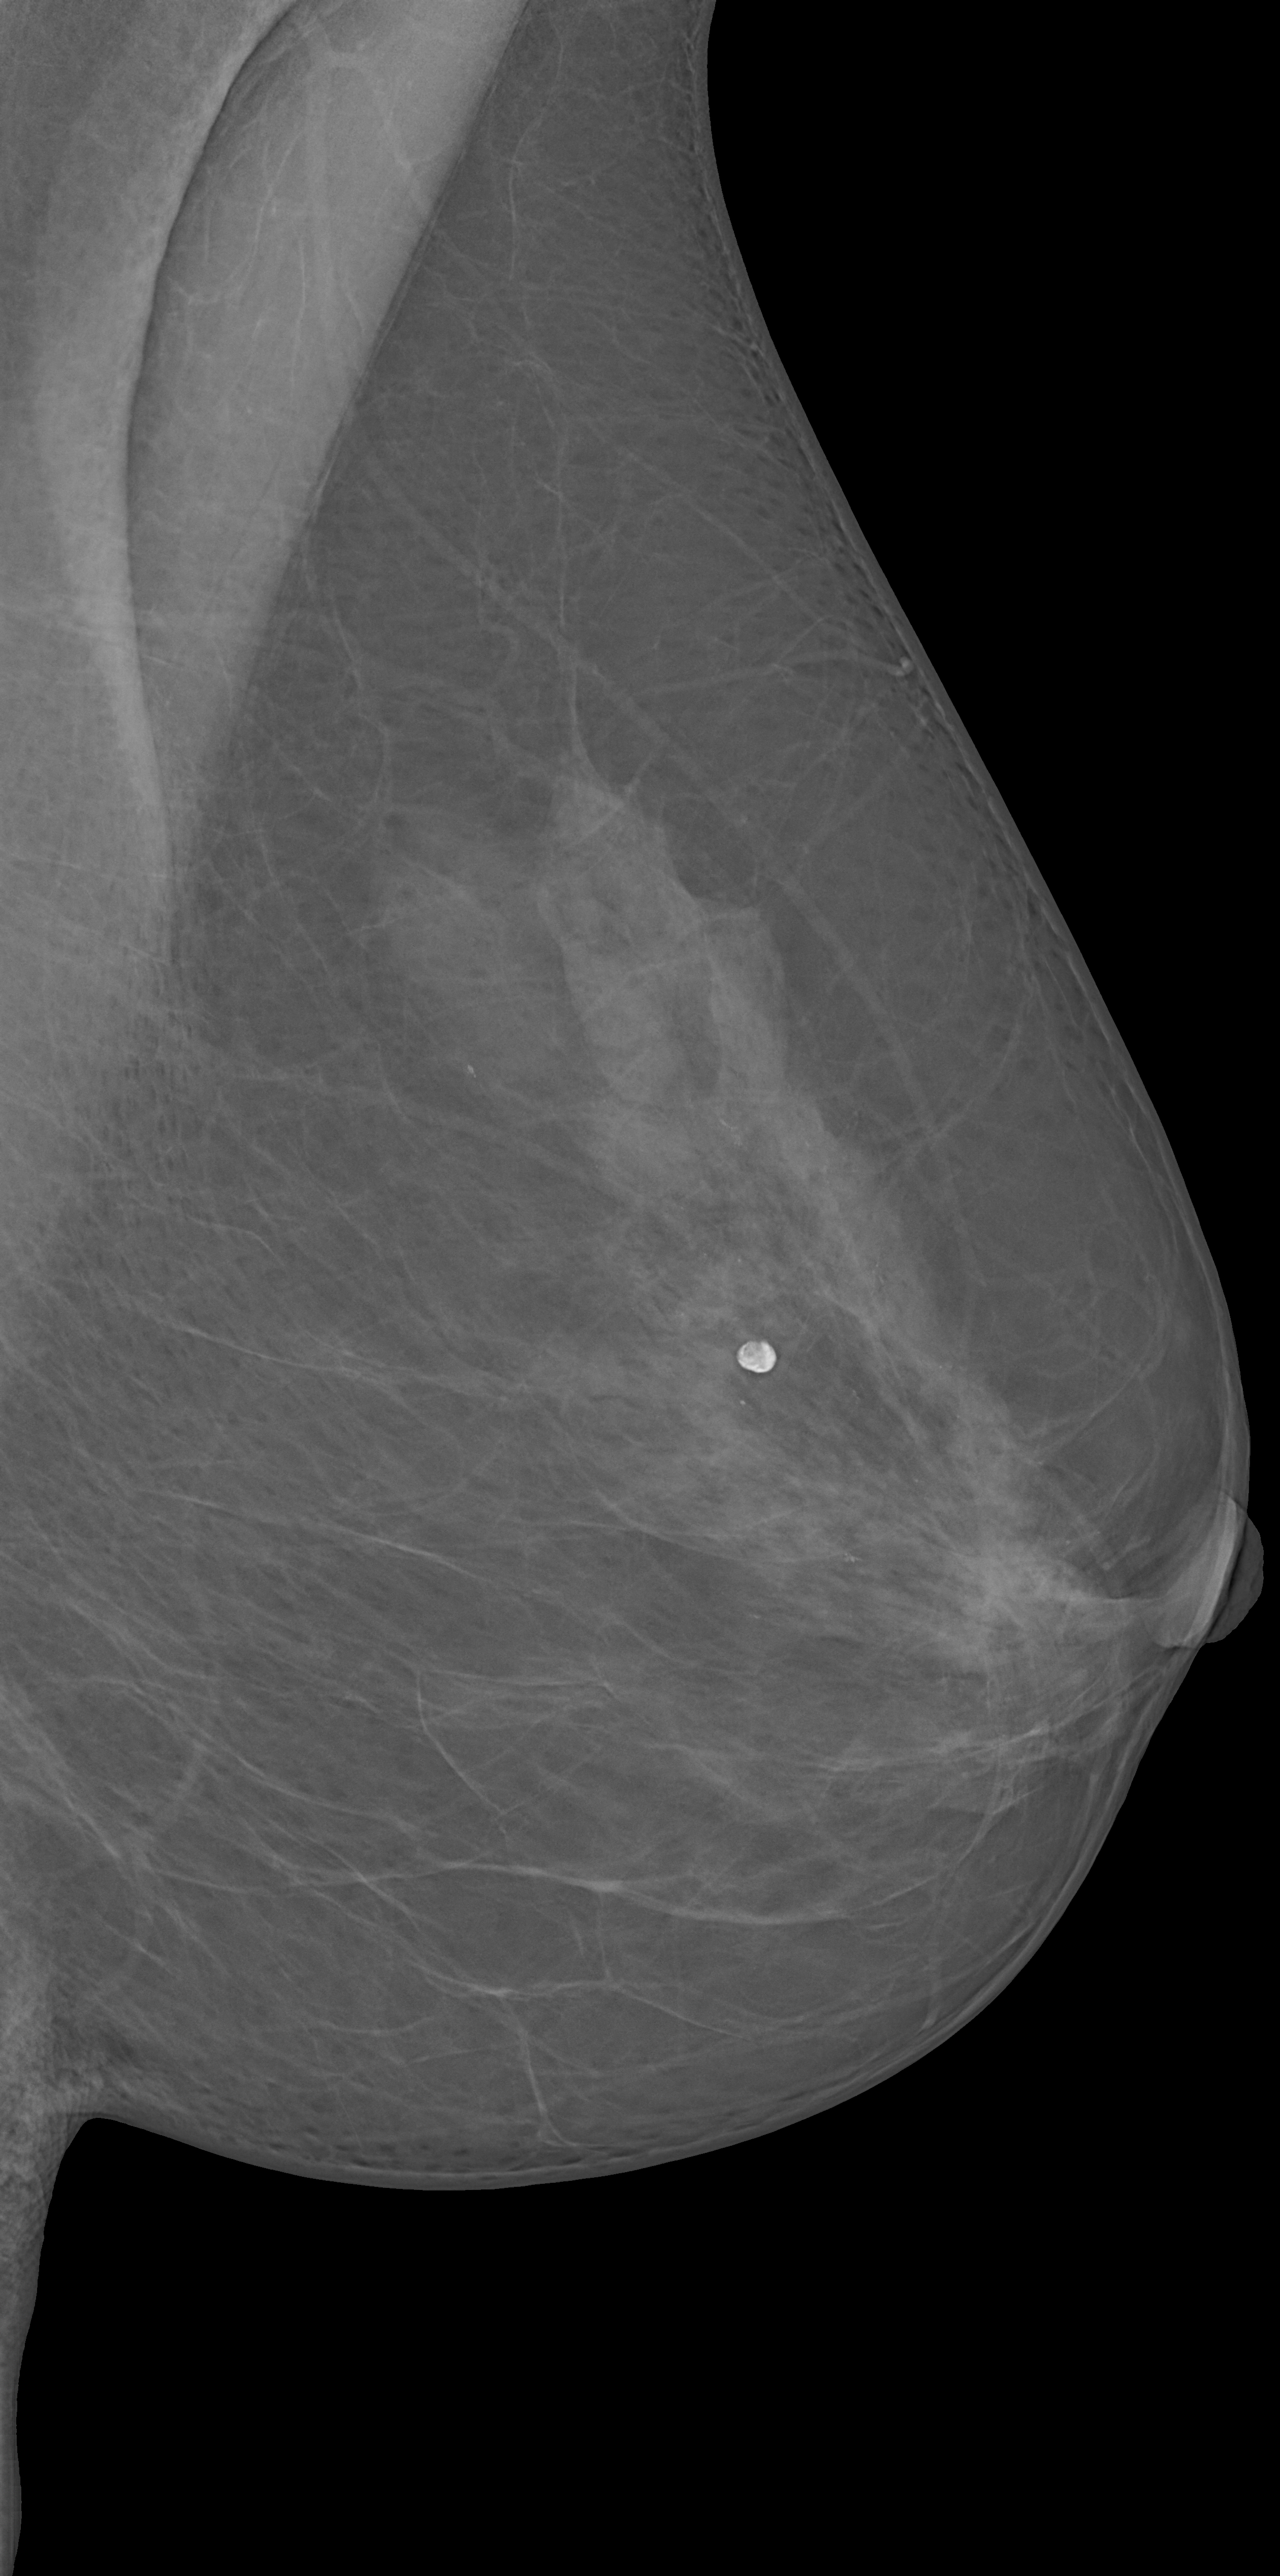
Examination: mammography. Left breast, mediolateral oblique (MLO) view.
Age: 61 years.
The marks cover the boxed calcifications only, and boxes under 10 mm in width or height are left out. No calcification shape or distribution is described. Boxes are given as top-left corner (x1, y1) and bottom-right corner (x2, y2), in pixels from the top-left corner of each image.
In image 1, one box marks microcalcifications, at {"x1": 688, "y1": 1096, "x2": 909, "y2": 1468}.
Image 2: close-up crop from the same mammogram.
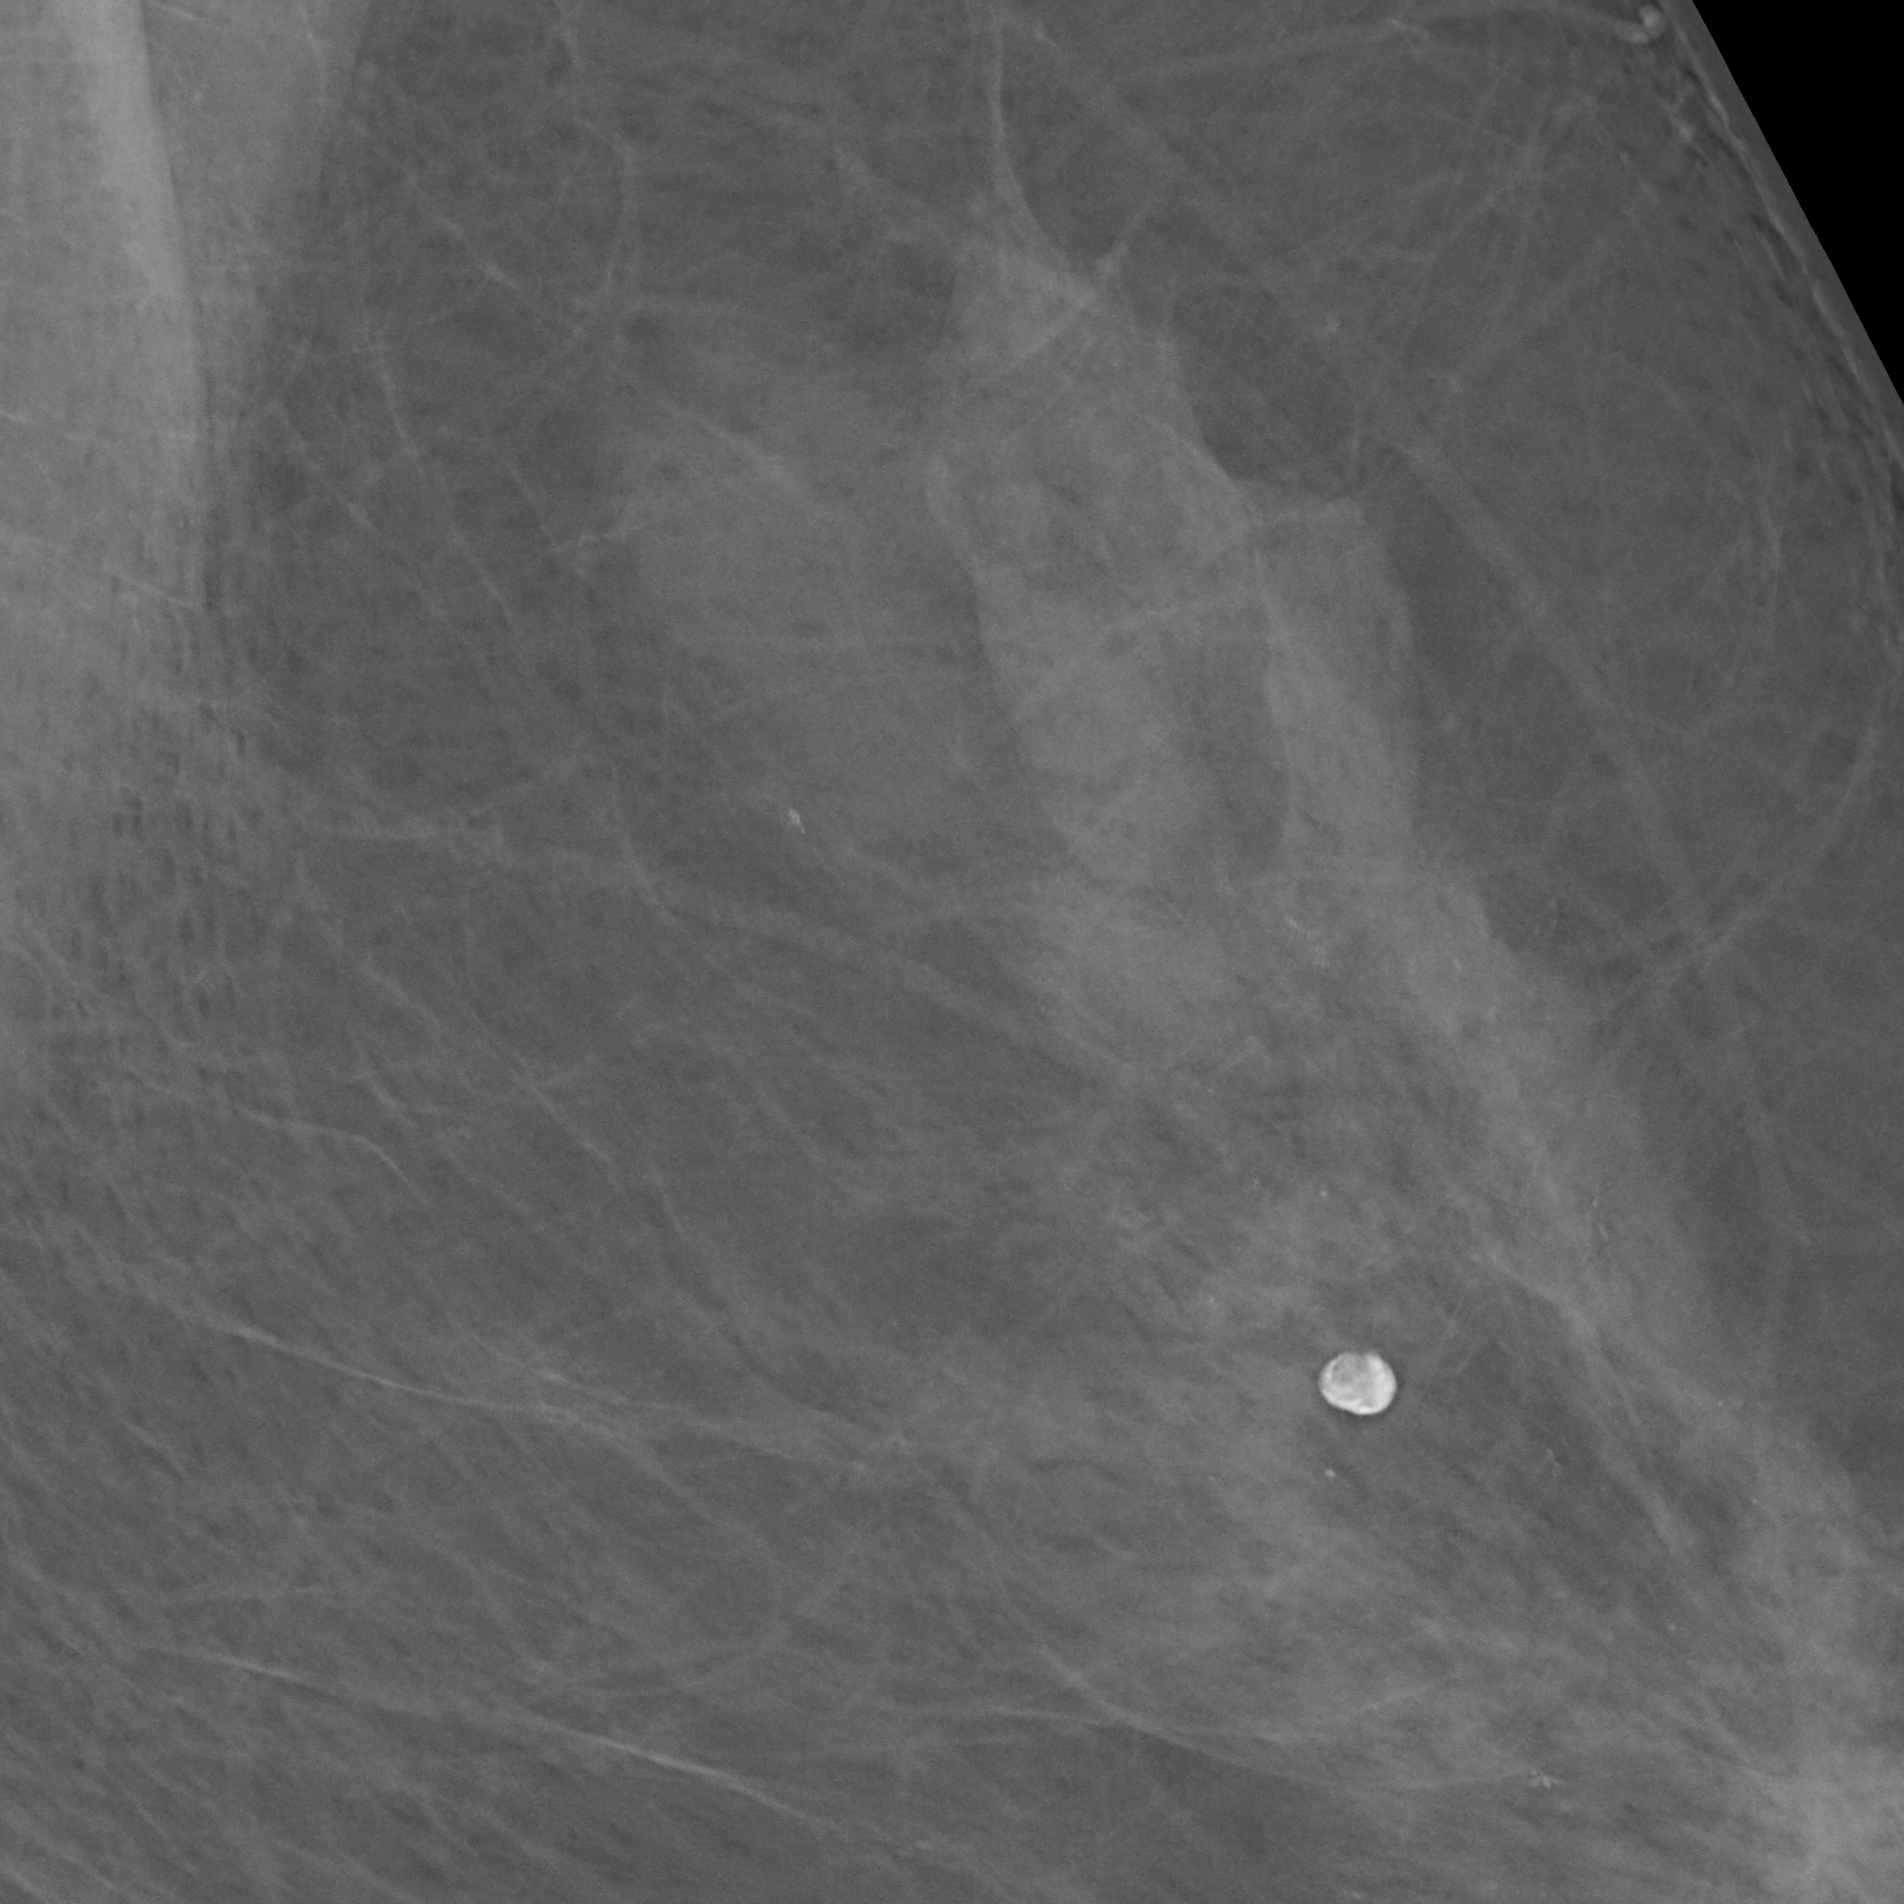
In image 2, the box around the marked calcifications lies at {"x1": 1222, "y1": 870, "x2": 1658, "y2": 1602}.